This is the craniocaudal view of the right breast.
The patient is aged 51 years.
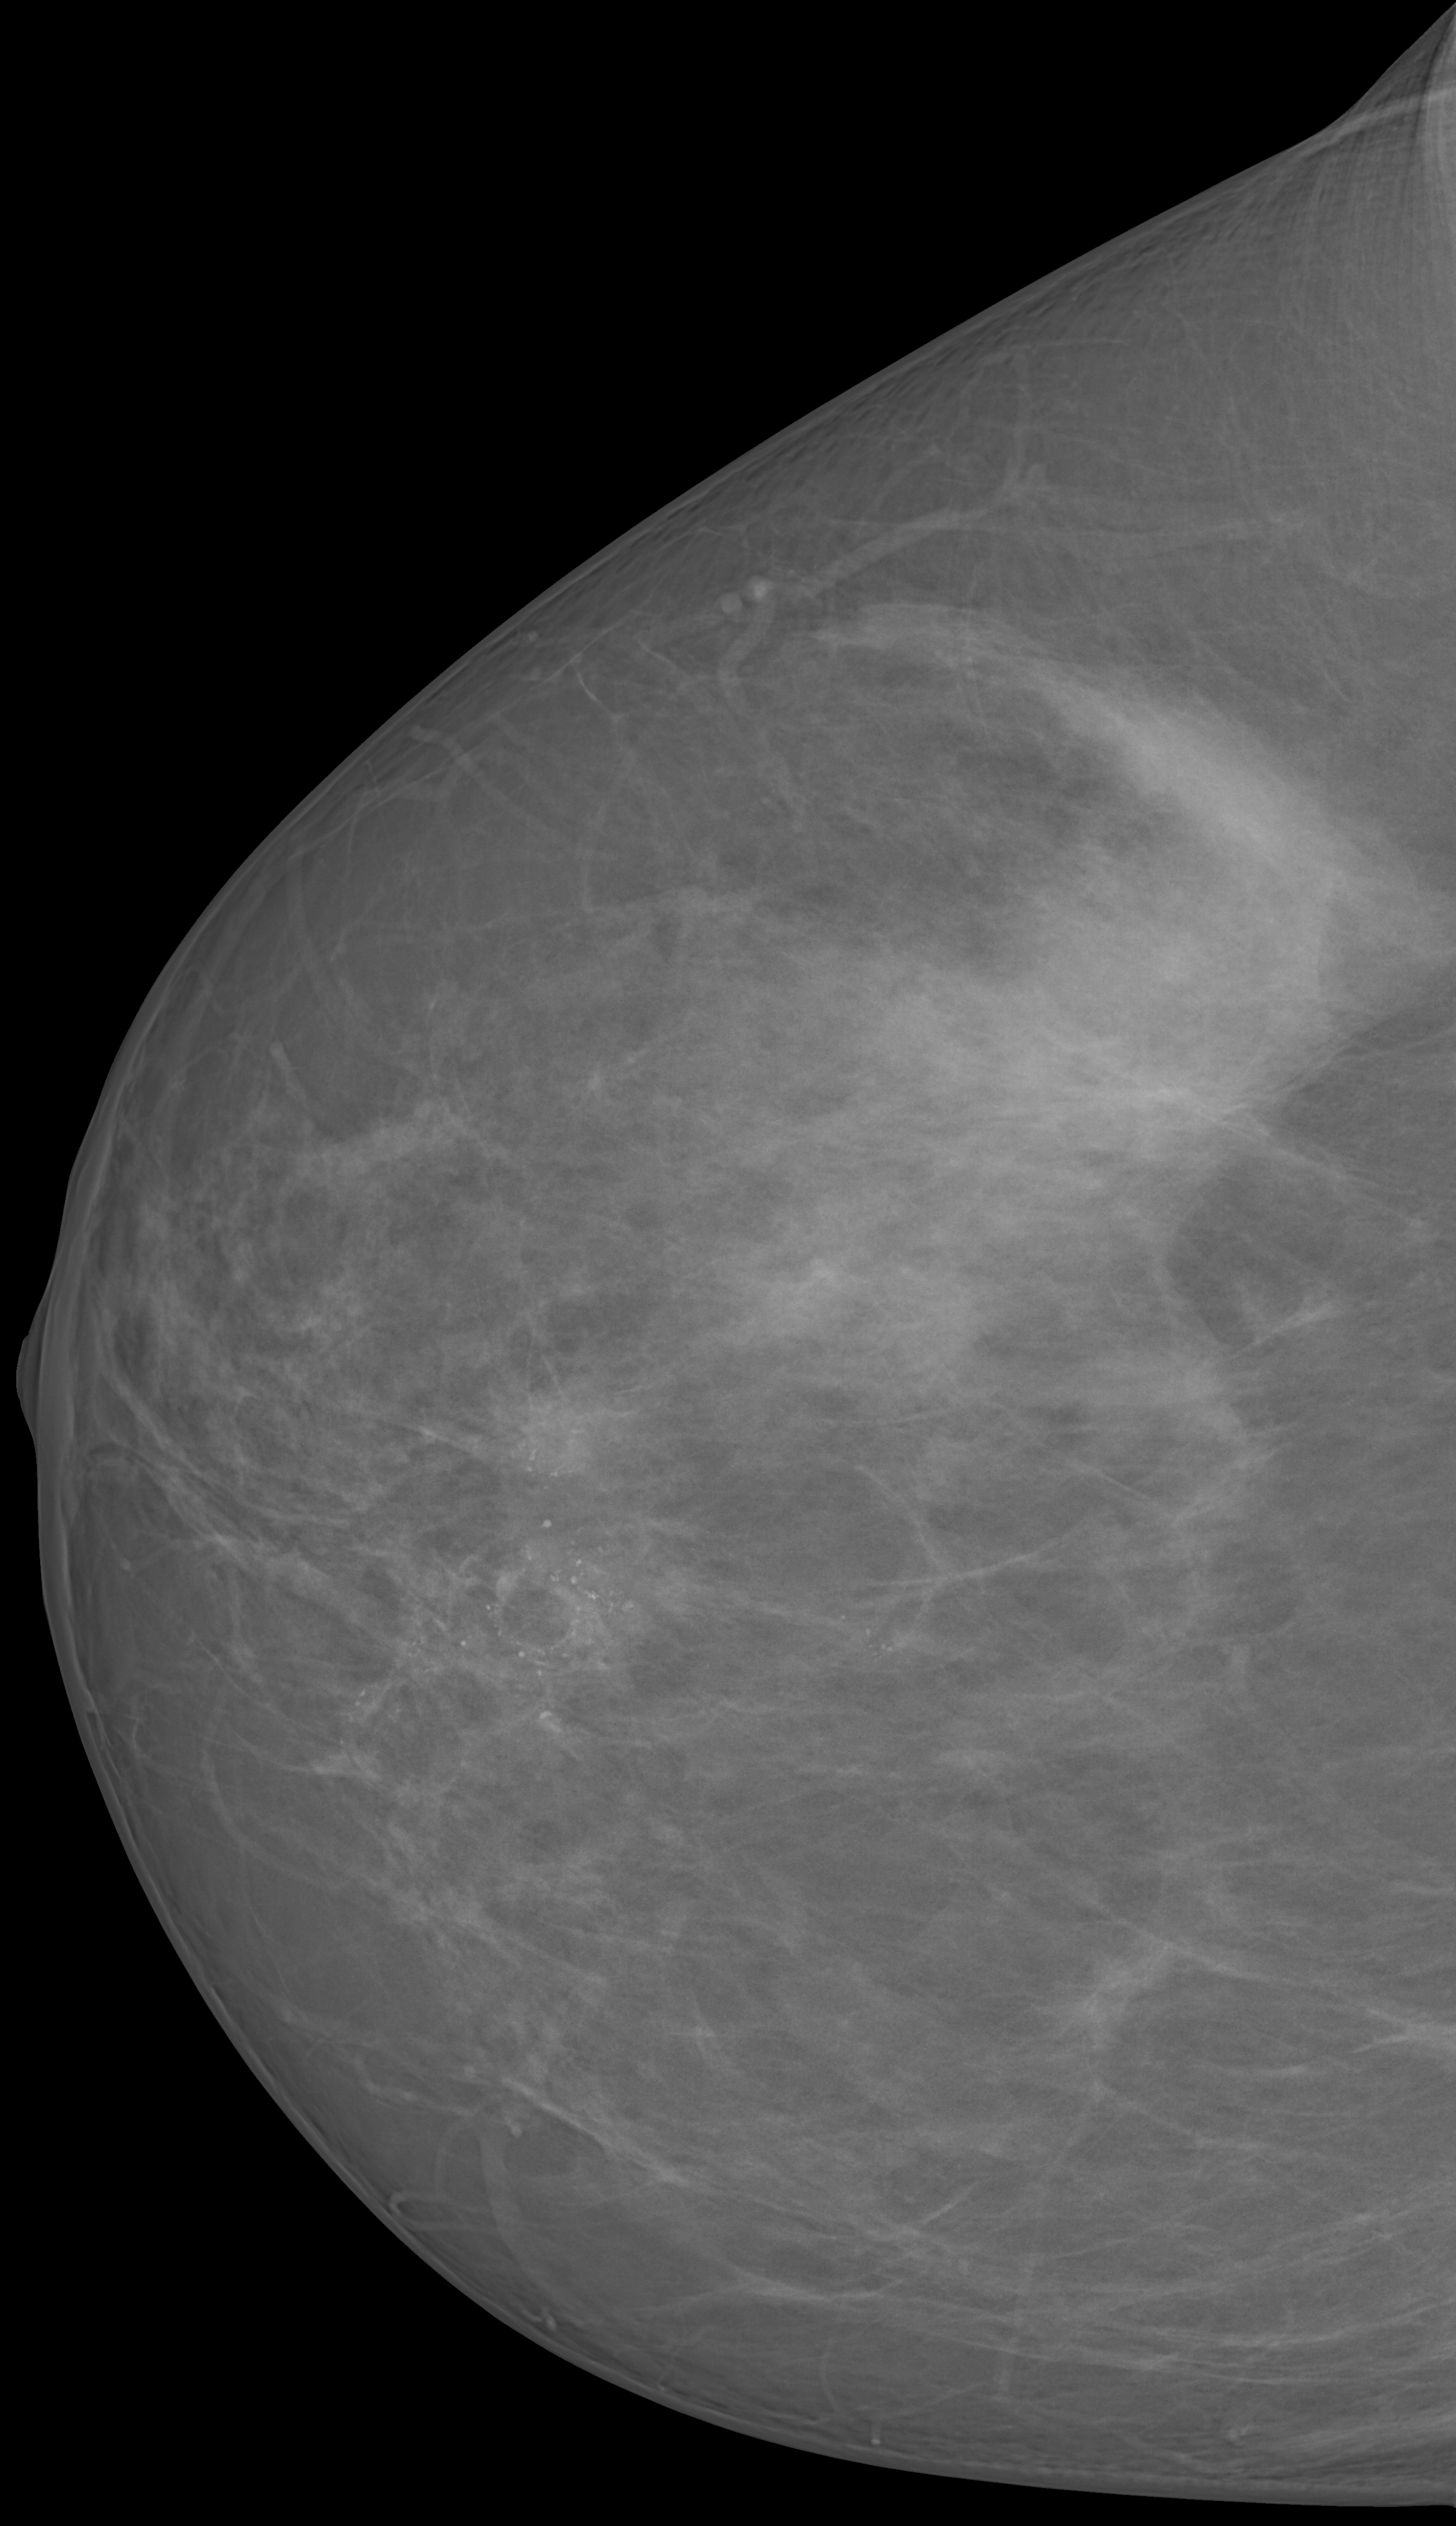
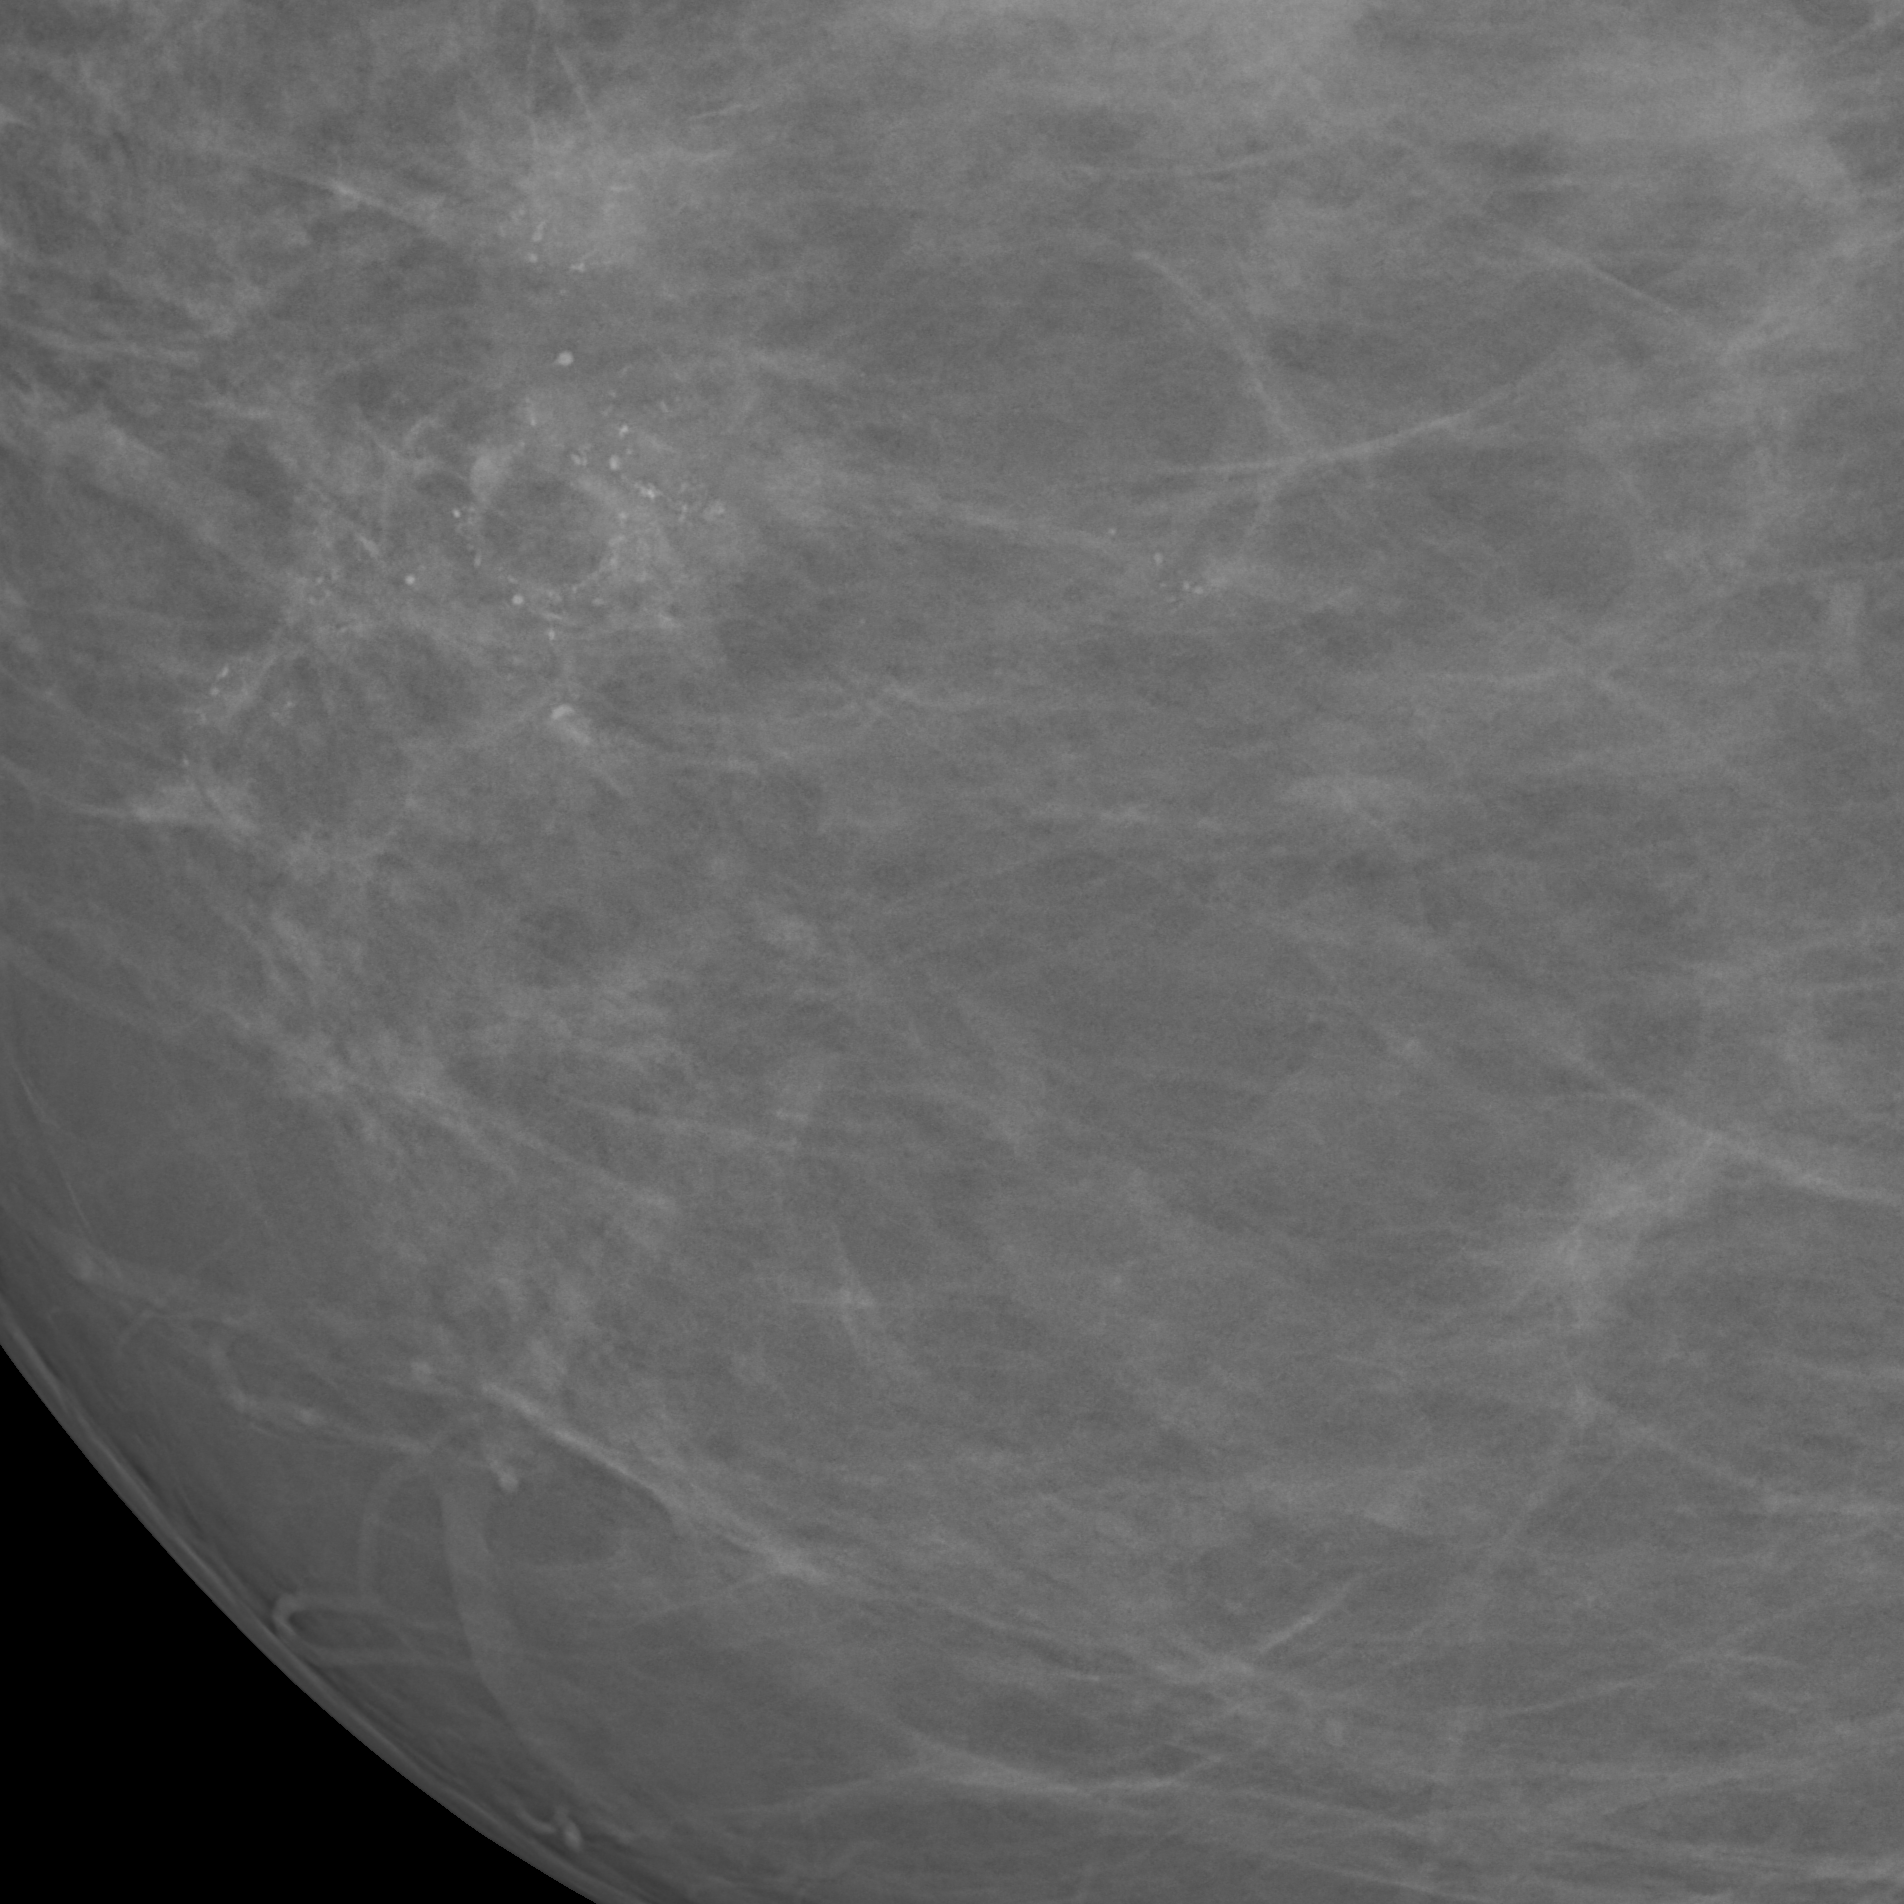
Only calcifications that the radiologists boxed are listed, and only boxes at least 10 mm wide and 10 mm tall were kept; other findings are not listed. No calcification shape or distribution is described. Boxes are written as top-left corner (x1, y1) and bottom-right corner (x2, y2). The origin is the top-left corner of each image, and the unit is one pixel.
The radiologists marked microcalcifications in image 1: (x1=275, y1=1387, x2=935, y2=1751).
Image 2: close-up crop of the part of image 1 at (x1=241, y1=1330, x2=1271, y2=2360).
In image 2, the box around the marked calcifications lies at (x1=63, y1=106, x2=1283, y2=778).